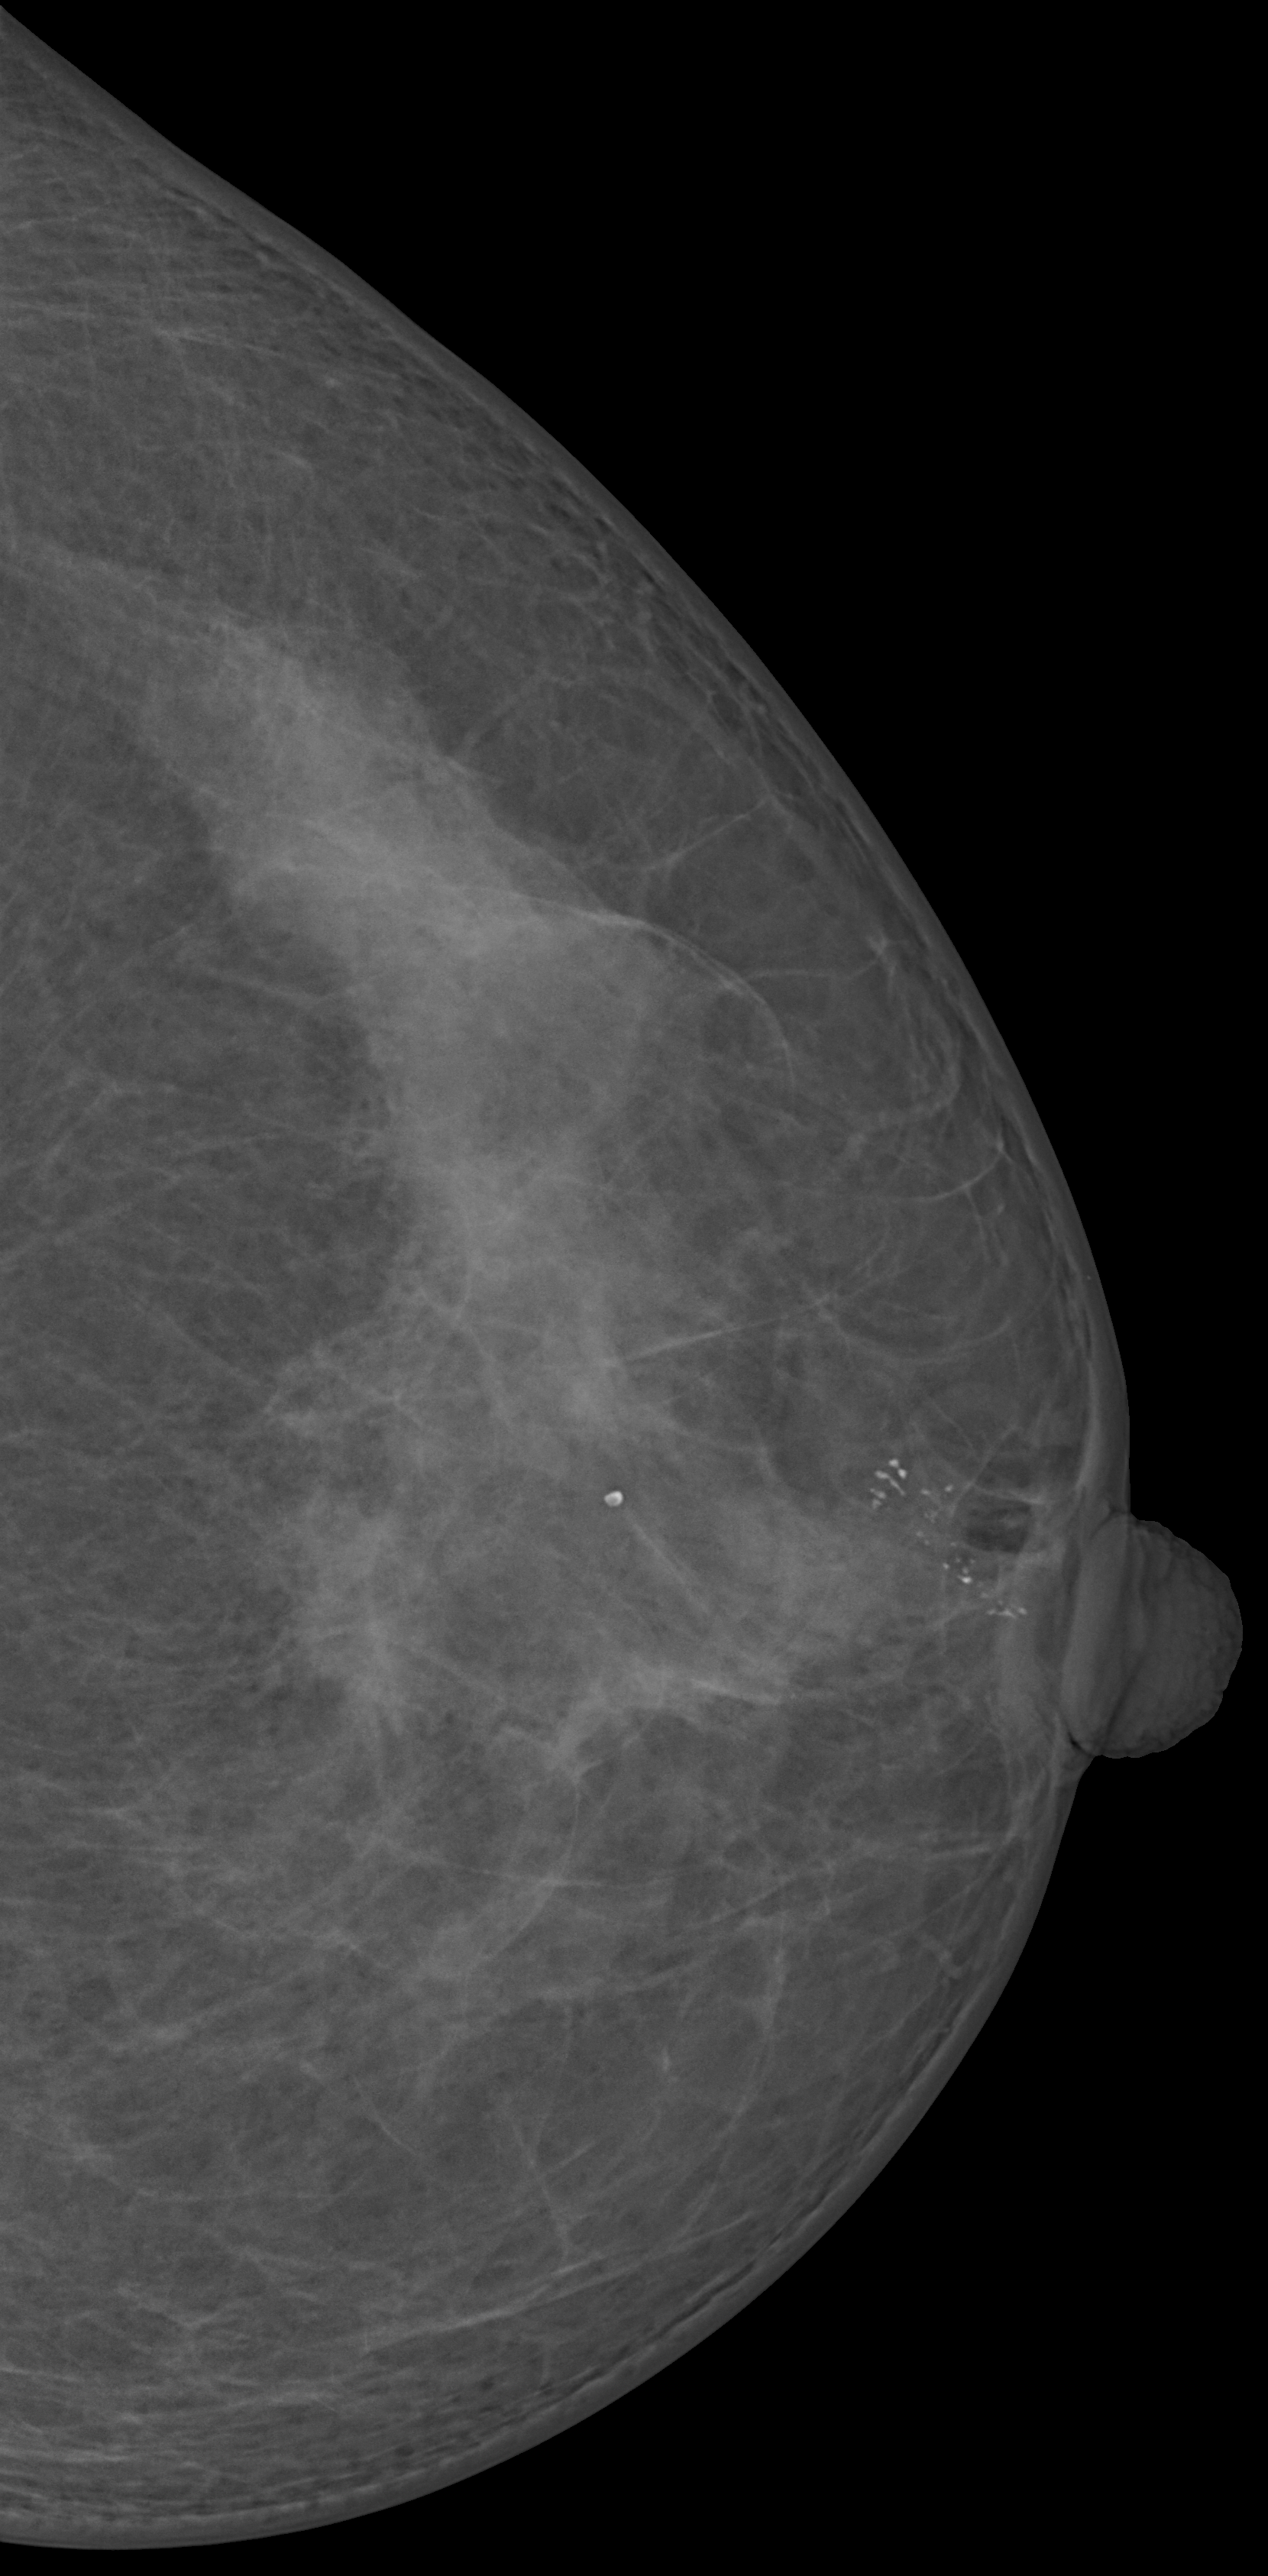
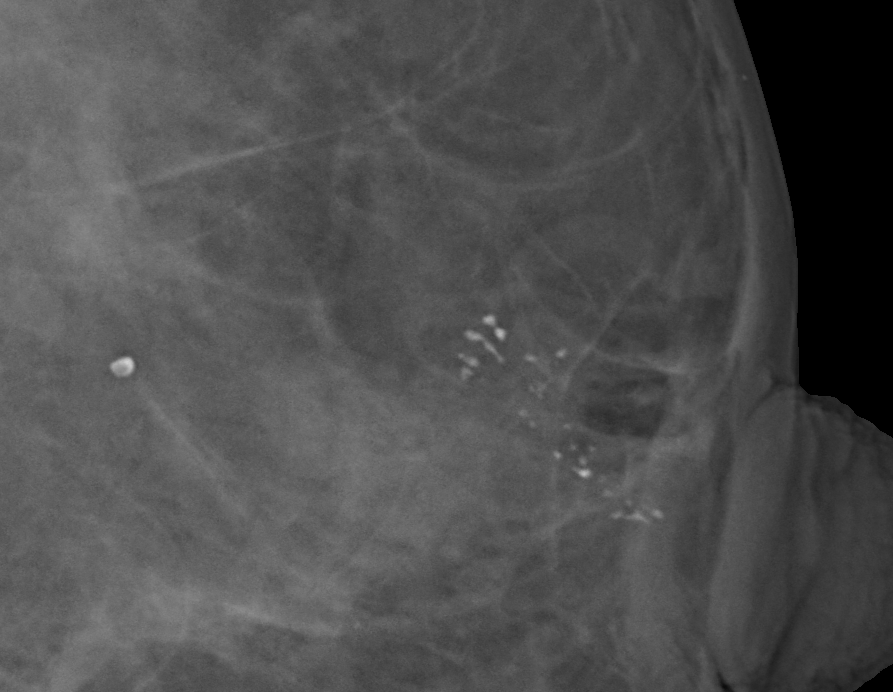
Left craniocaudal mammogram.
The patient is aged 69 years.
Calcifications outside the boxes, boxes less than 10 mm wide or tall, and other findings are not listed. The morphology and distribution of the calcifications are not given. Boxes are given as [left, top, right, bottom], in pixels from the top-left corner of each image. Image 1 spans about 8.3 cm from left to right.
{"image": 1, "finding": "calcifications", "boxes": [[860, 1443, 1053, 1637]], "box_sizes": ["13 x 13 mm"]}
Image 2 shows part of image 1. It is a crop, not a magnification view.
{"image": 2, "finding": "calcifications", "boxes": [[445, 294, 697, 548]]}